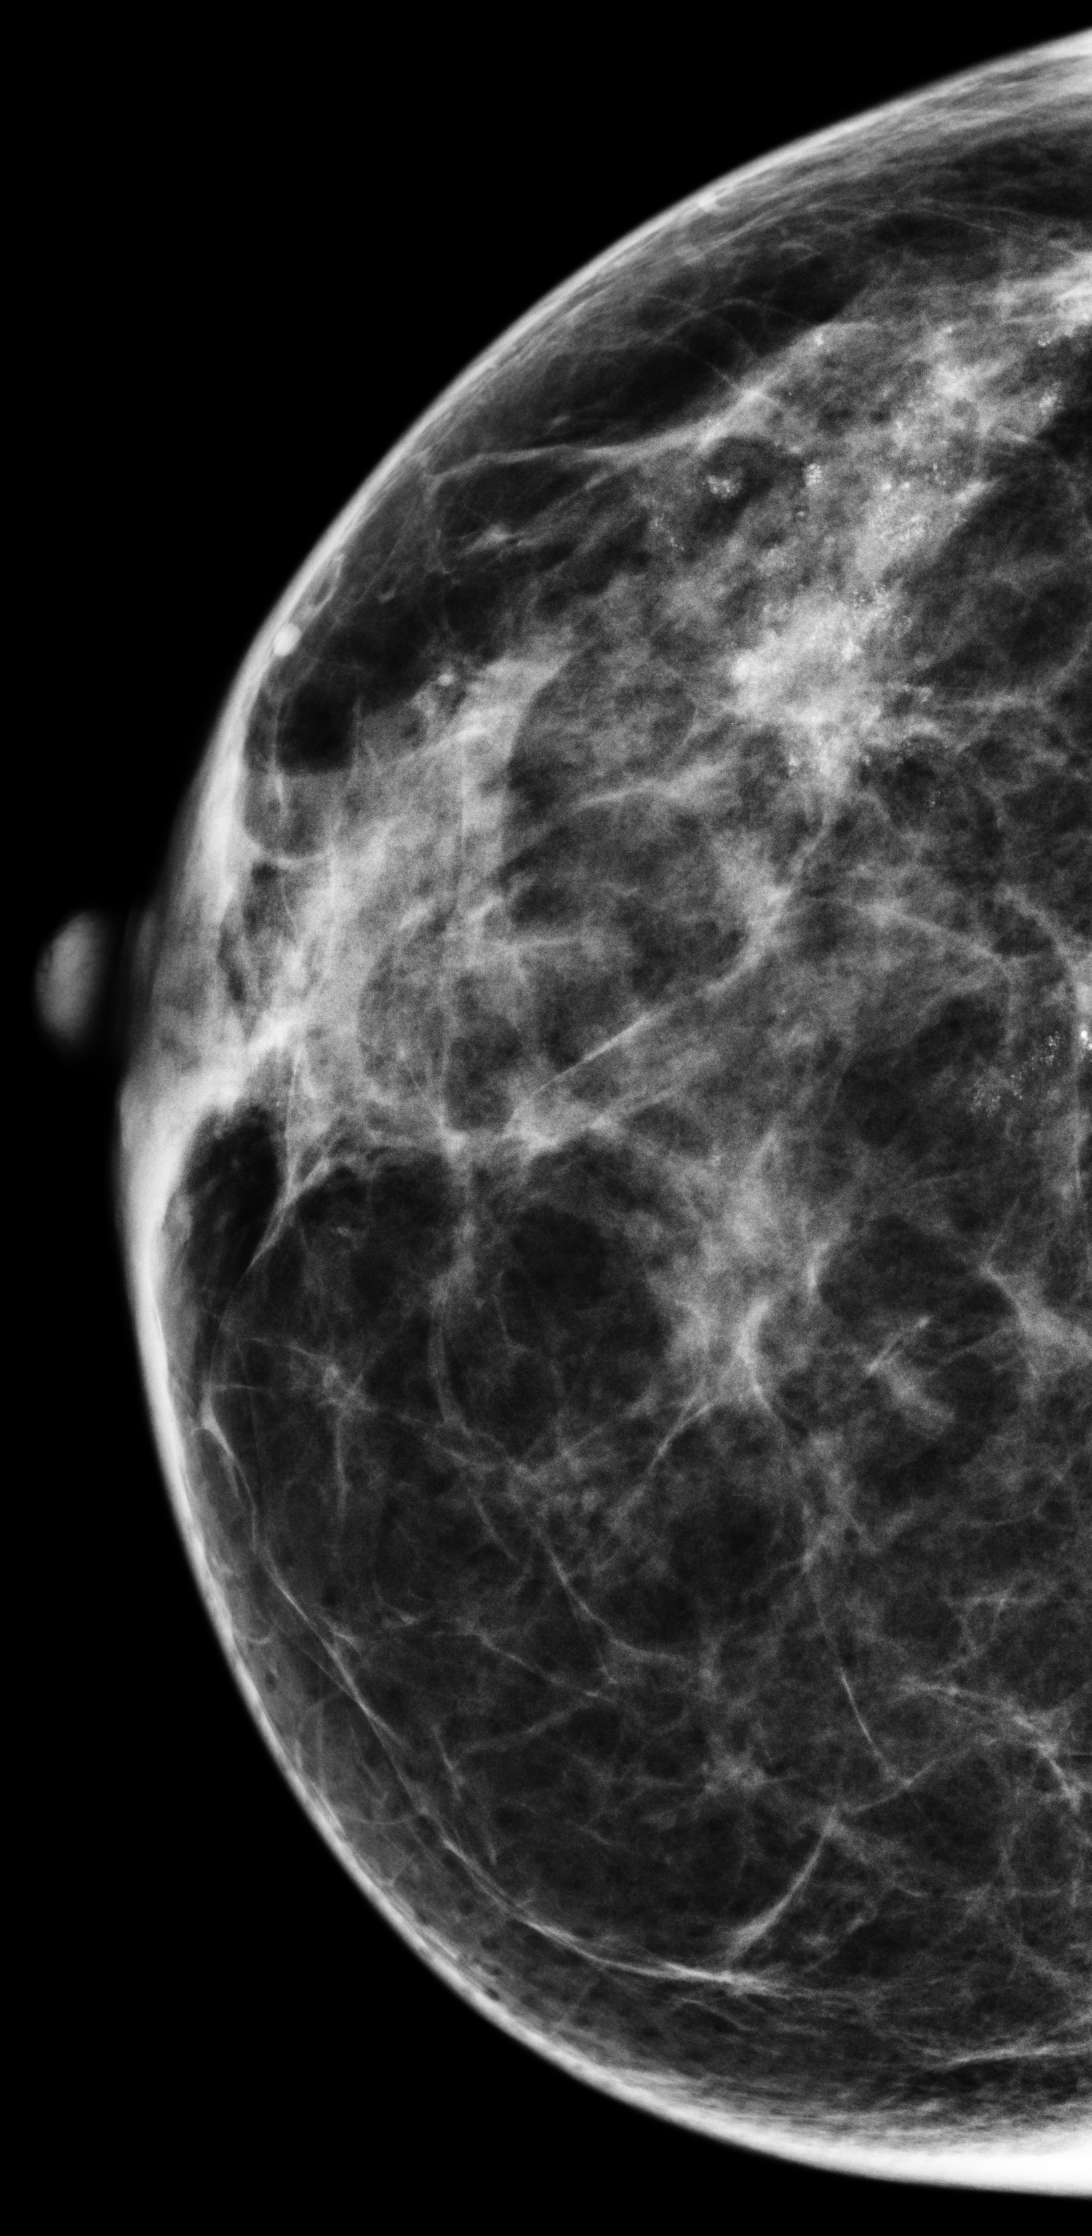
Mammogram of the right breast, craniocaudal view.
The image comes from a Hologic system.
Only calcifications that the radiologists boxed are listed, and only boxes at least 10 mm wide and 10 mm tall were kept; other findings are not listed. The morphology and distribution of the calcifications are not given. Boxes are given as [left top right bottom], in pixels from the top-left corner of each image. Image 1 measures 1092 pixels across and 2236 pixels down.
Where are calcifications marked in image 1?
In image 1, two boxes mark calcifications, at [672 271 1069 879] and [945 998 1092 1163].
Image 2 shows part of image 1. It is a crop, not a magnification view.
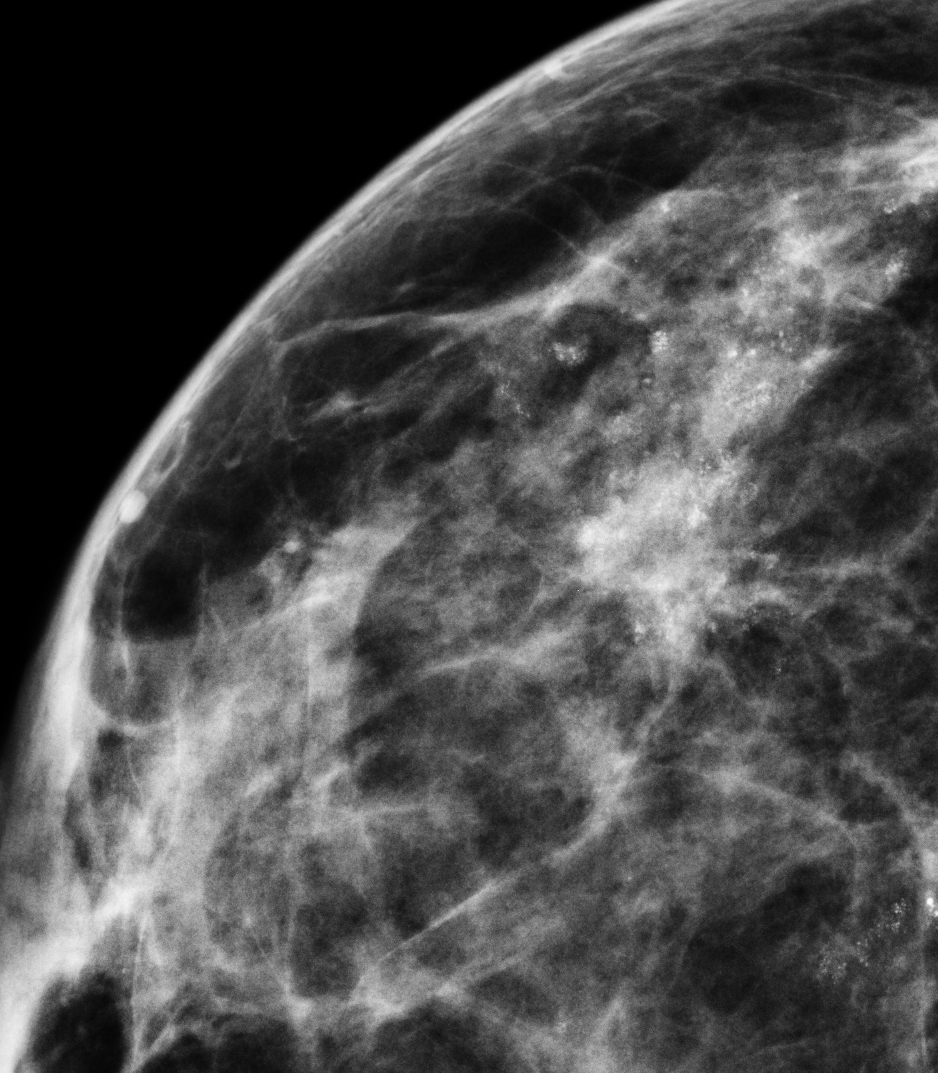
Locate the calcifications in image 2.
In image 2, the boxes around the marked calcifications lie at [518 138 915 746] and [791 865 938 1030].